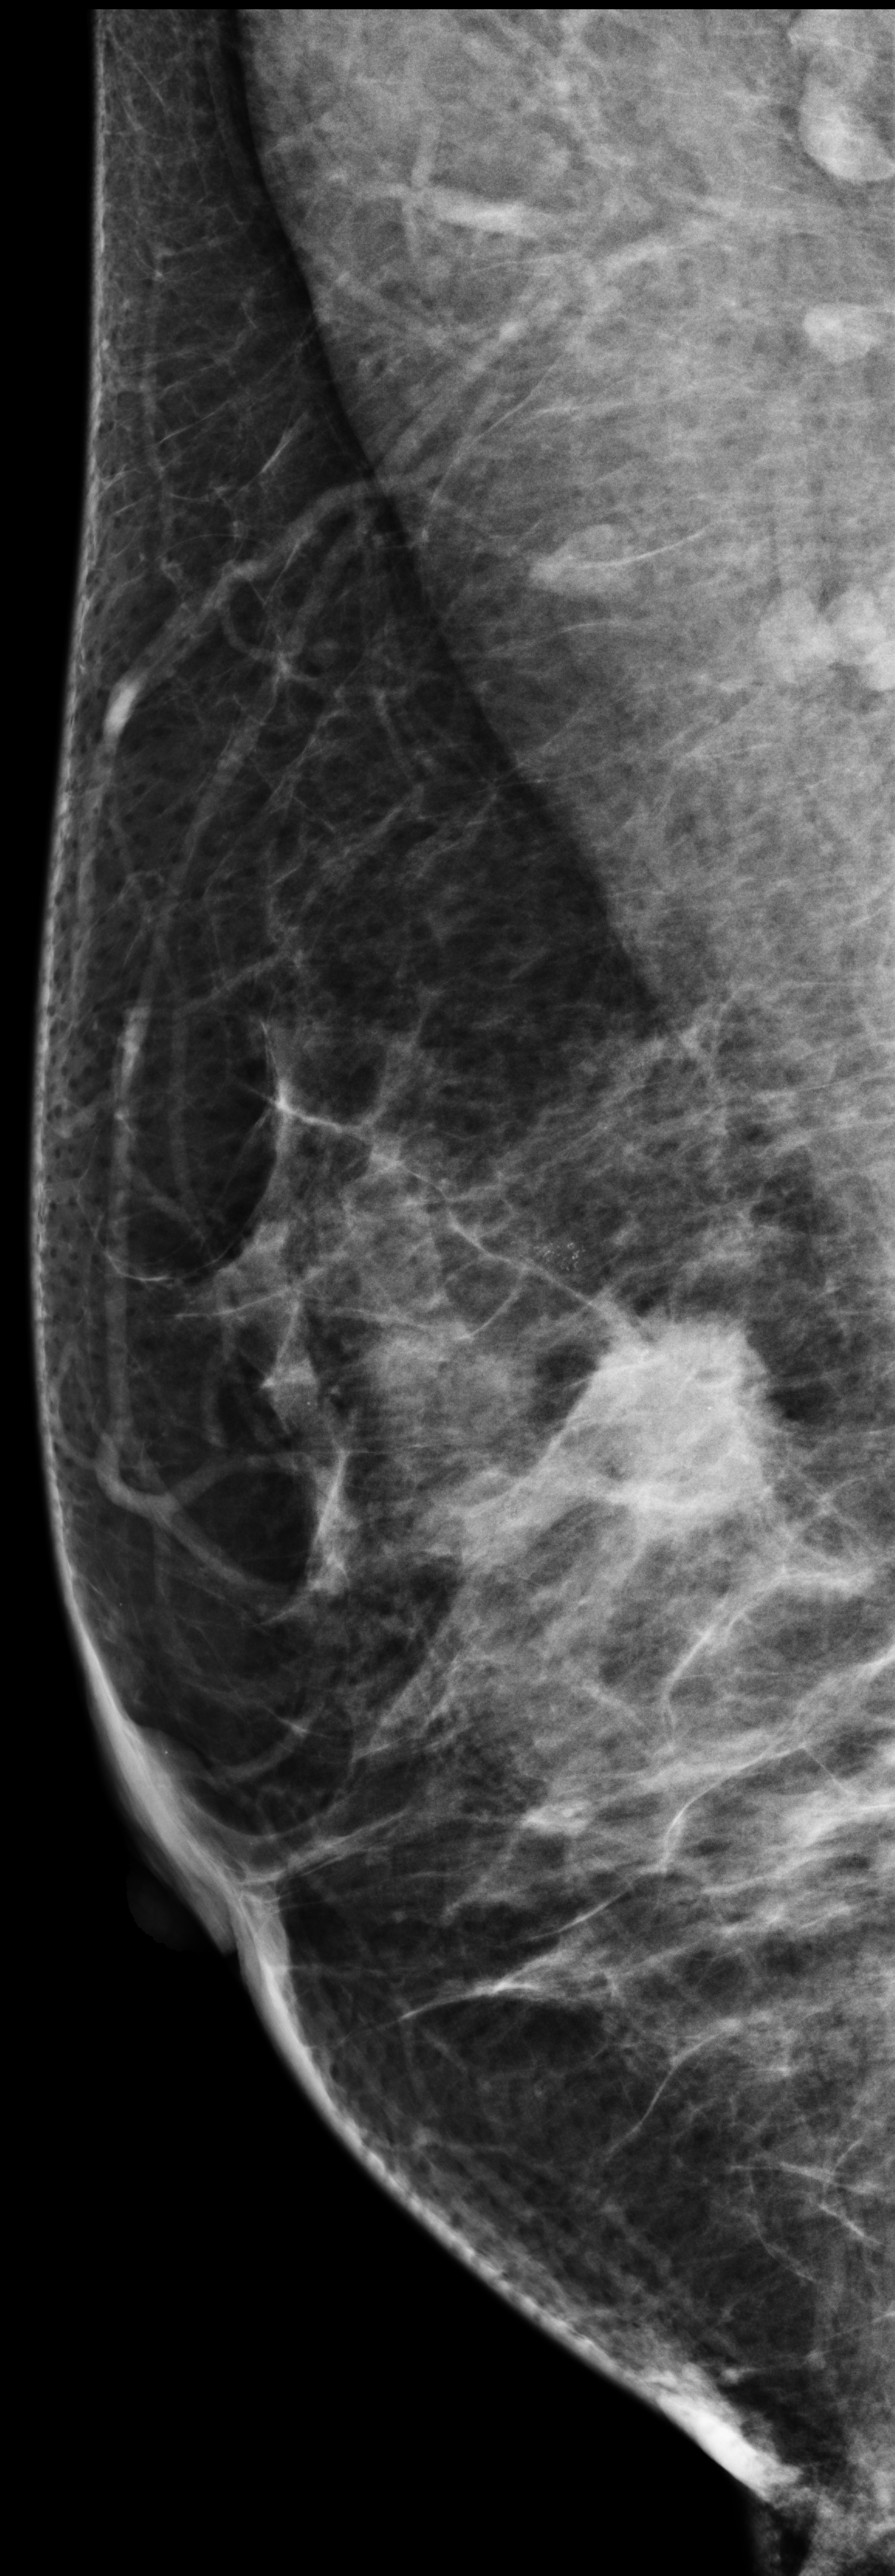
Digital mammography, right breast, mediolateral oblique (MLO) projection.
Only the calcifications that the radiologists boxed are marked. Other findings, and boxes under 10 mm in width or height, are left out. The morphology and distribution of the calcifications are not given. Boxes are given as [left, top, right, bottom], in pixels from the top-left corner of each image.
Marked microcalcifications in image 1: [511, 1204, 824, 1537]
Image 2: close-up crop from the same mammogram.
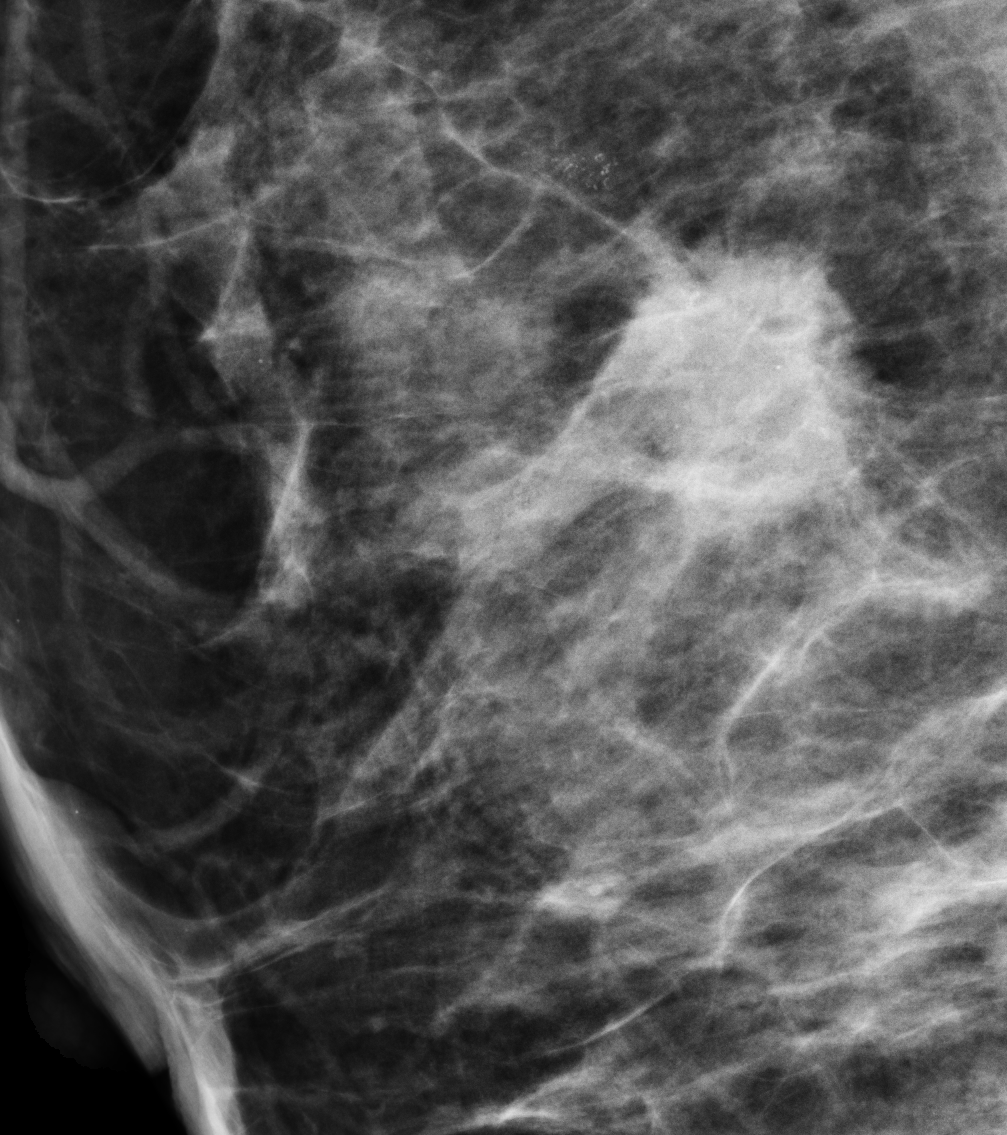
Marked microcalcifications in image 2: [522, 104, 926, 534]